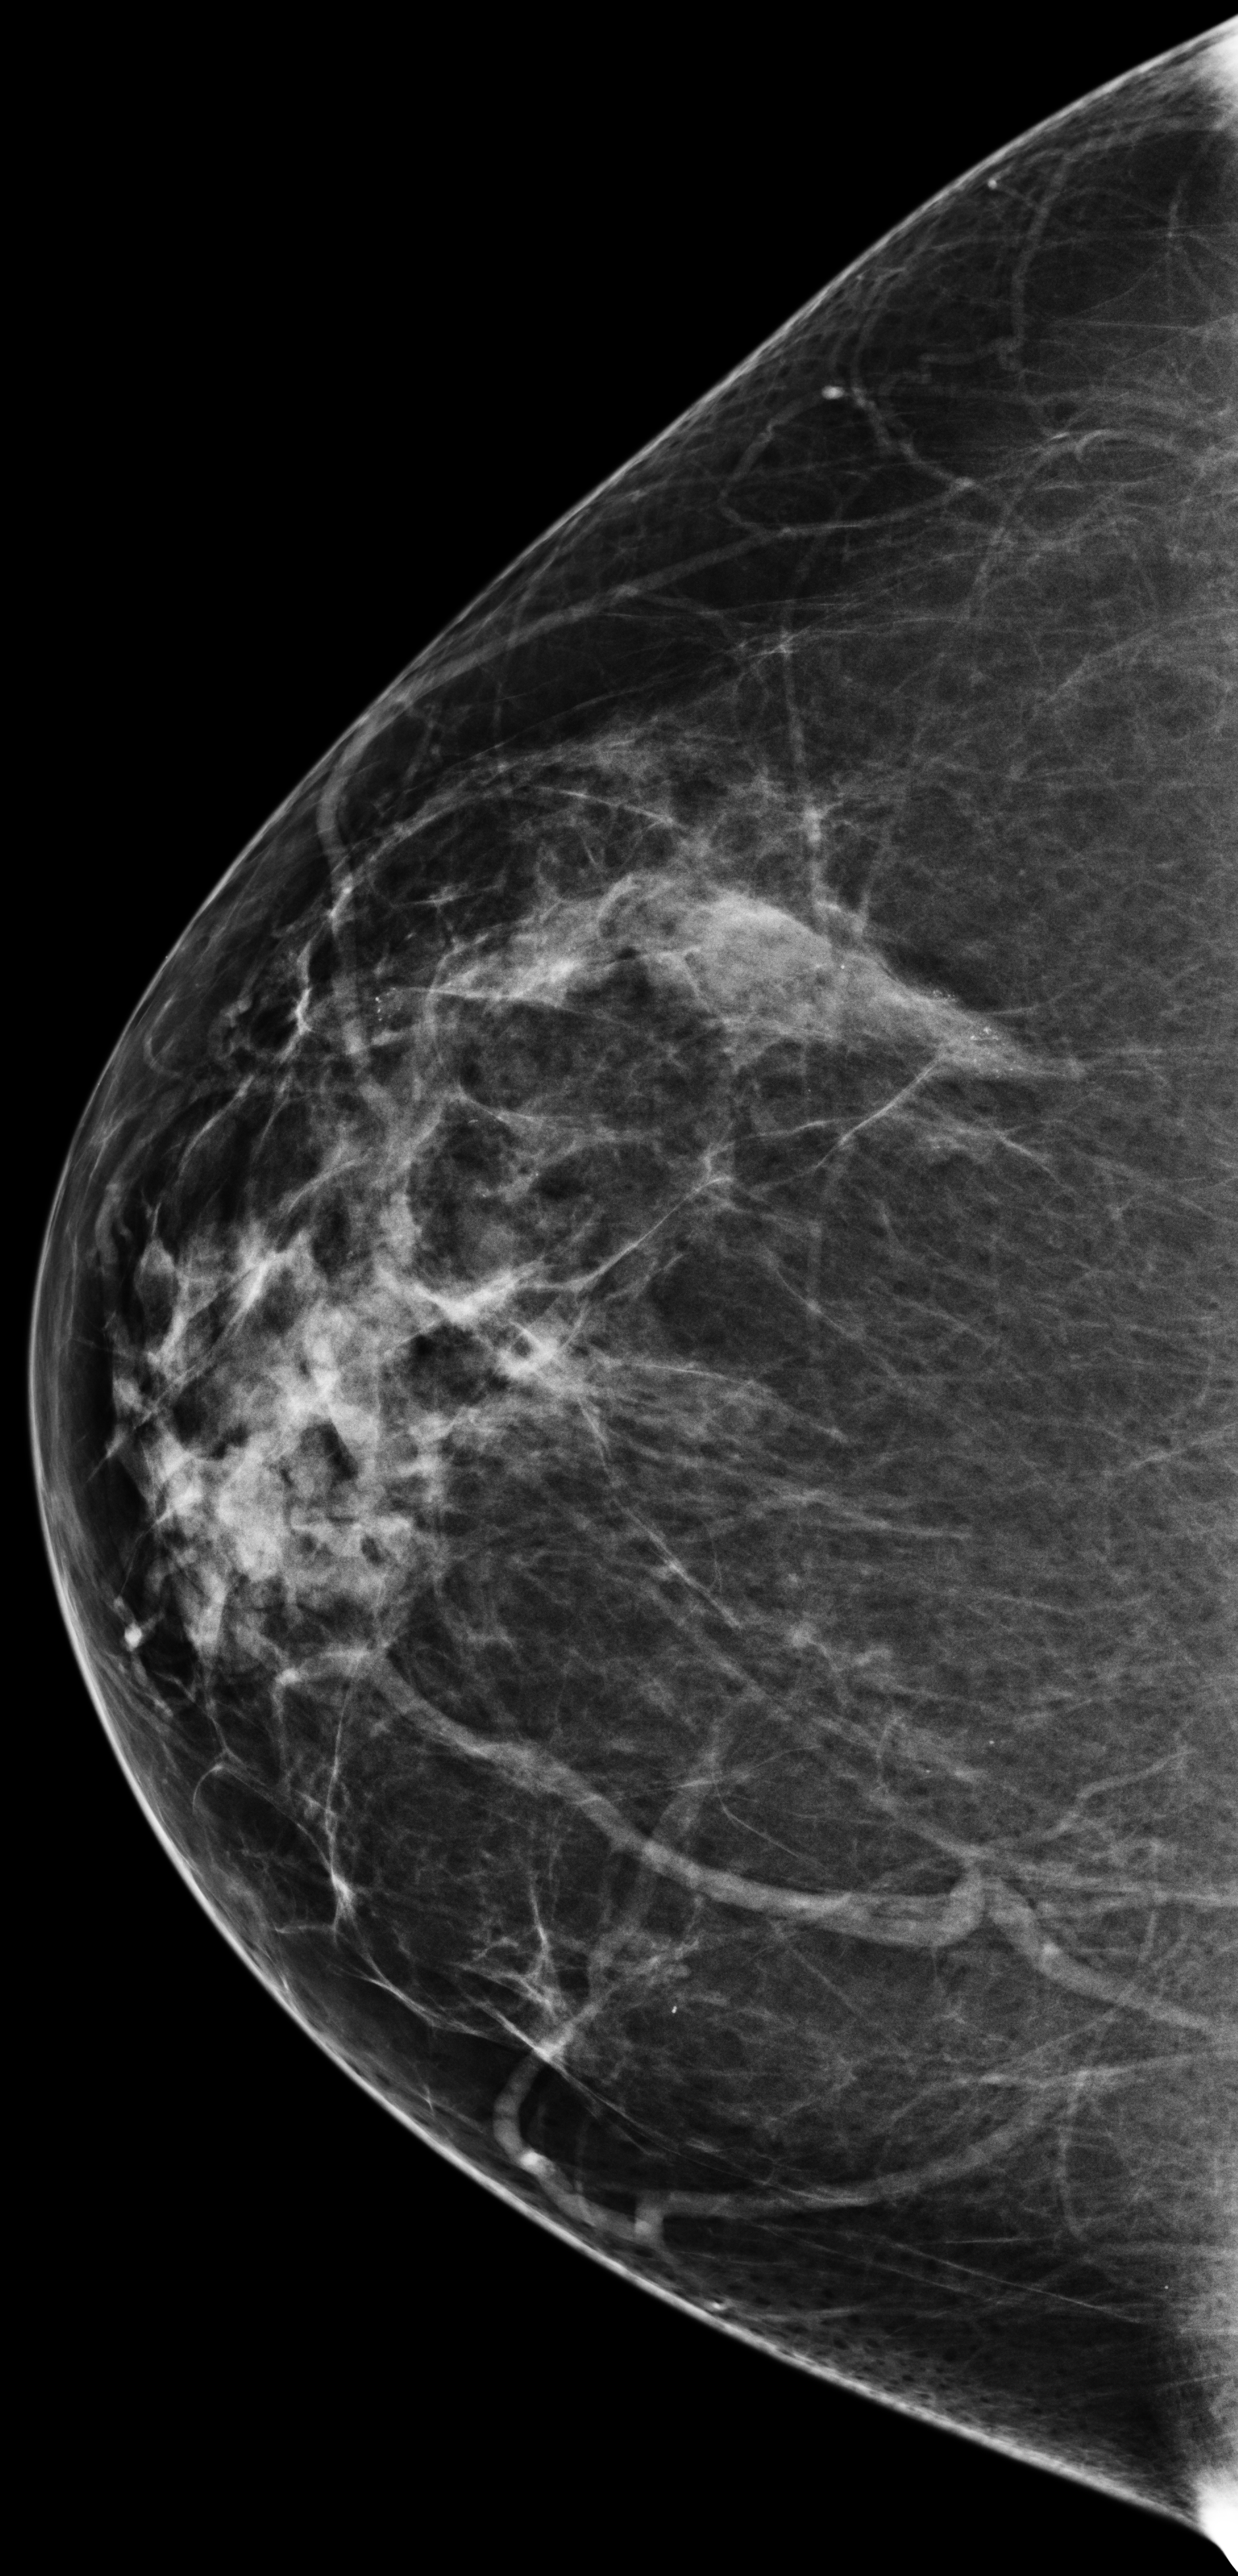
Right craniocaudal (CC) mammogram.
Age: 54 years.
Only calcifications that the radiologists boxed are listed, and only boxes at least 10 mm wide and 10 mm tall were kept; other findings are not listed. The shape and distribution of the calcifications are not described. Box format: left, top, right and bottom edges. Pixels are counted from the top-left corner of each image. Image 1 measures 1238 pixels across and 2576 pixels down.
The radiologists marked calcifications in image 1: {"left": 886, "top": 971, "right": 1078, "bottom": 1100}.
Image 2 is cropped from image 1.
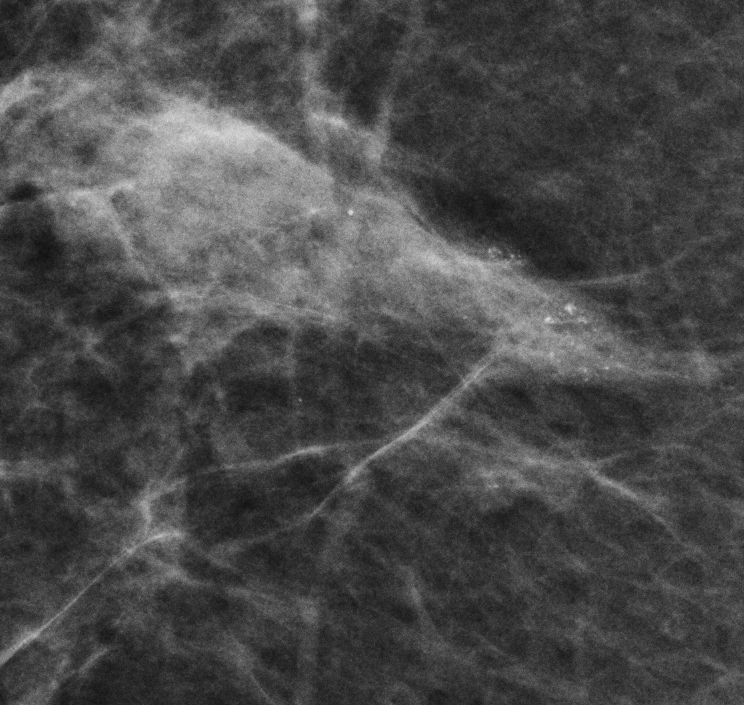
In image 2, one box marks calcifications, at {"left": 417, "top": 219, "right": 708, "bottom": 415}.